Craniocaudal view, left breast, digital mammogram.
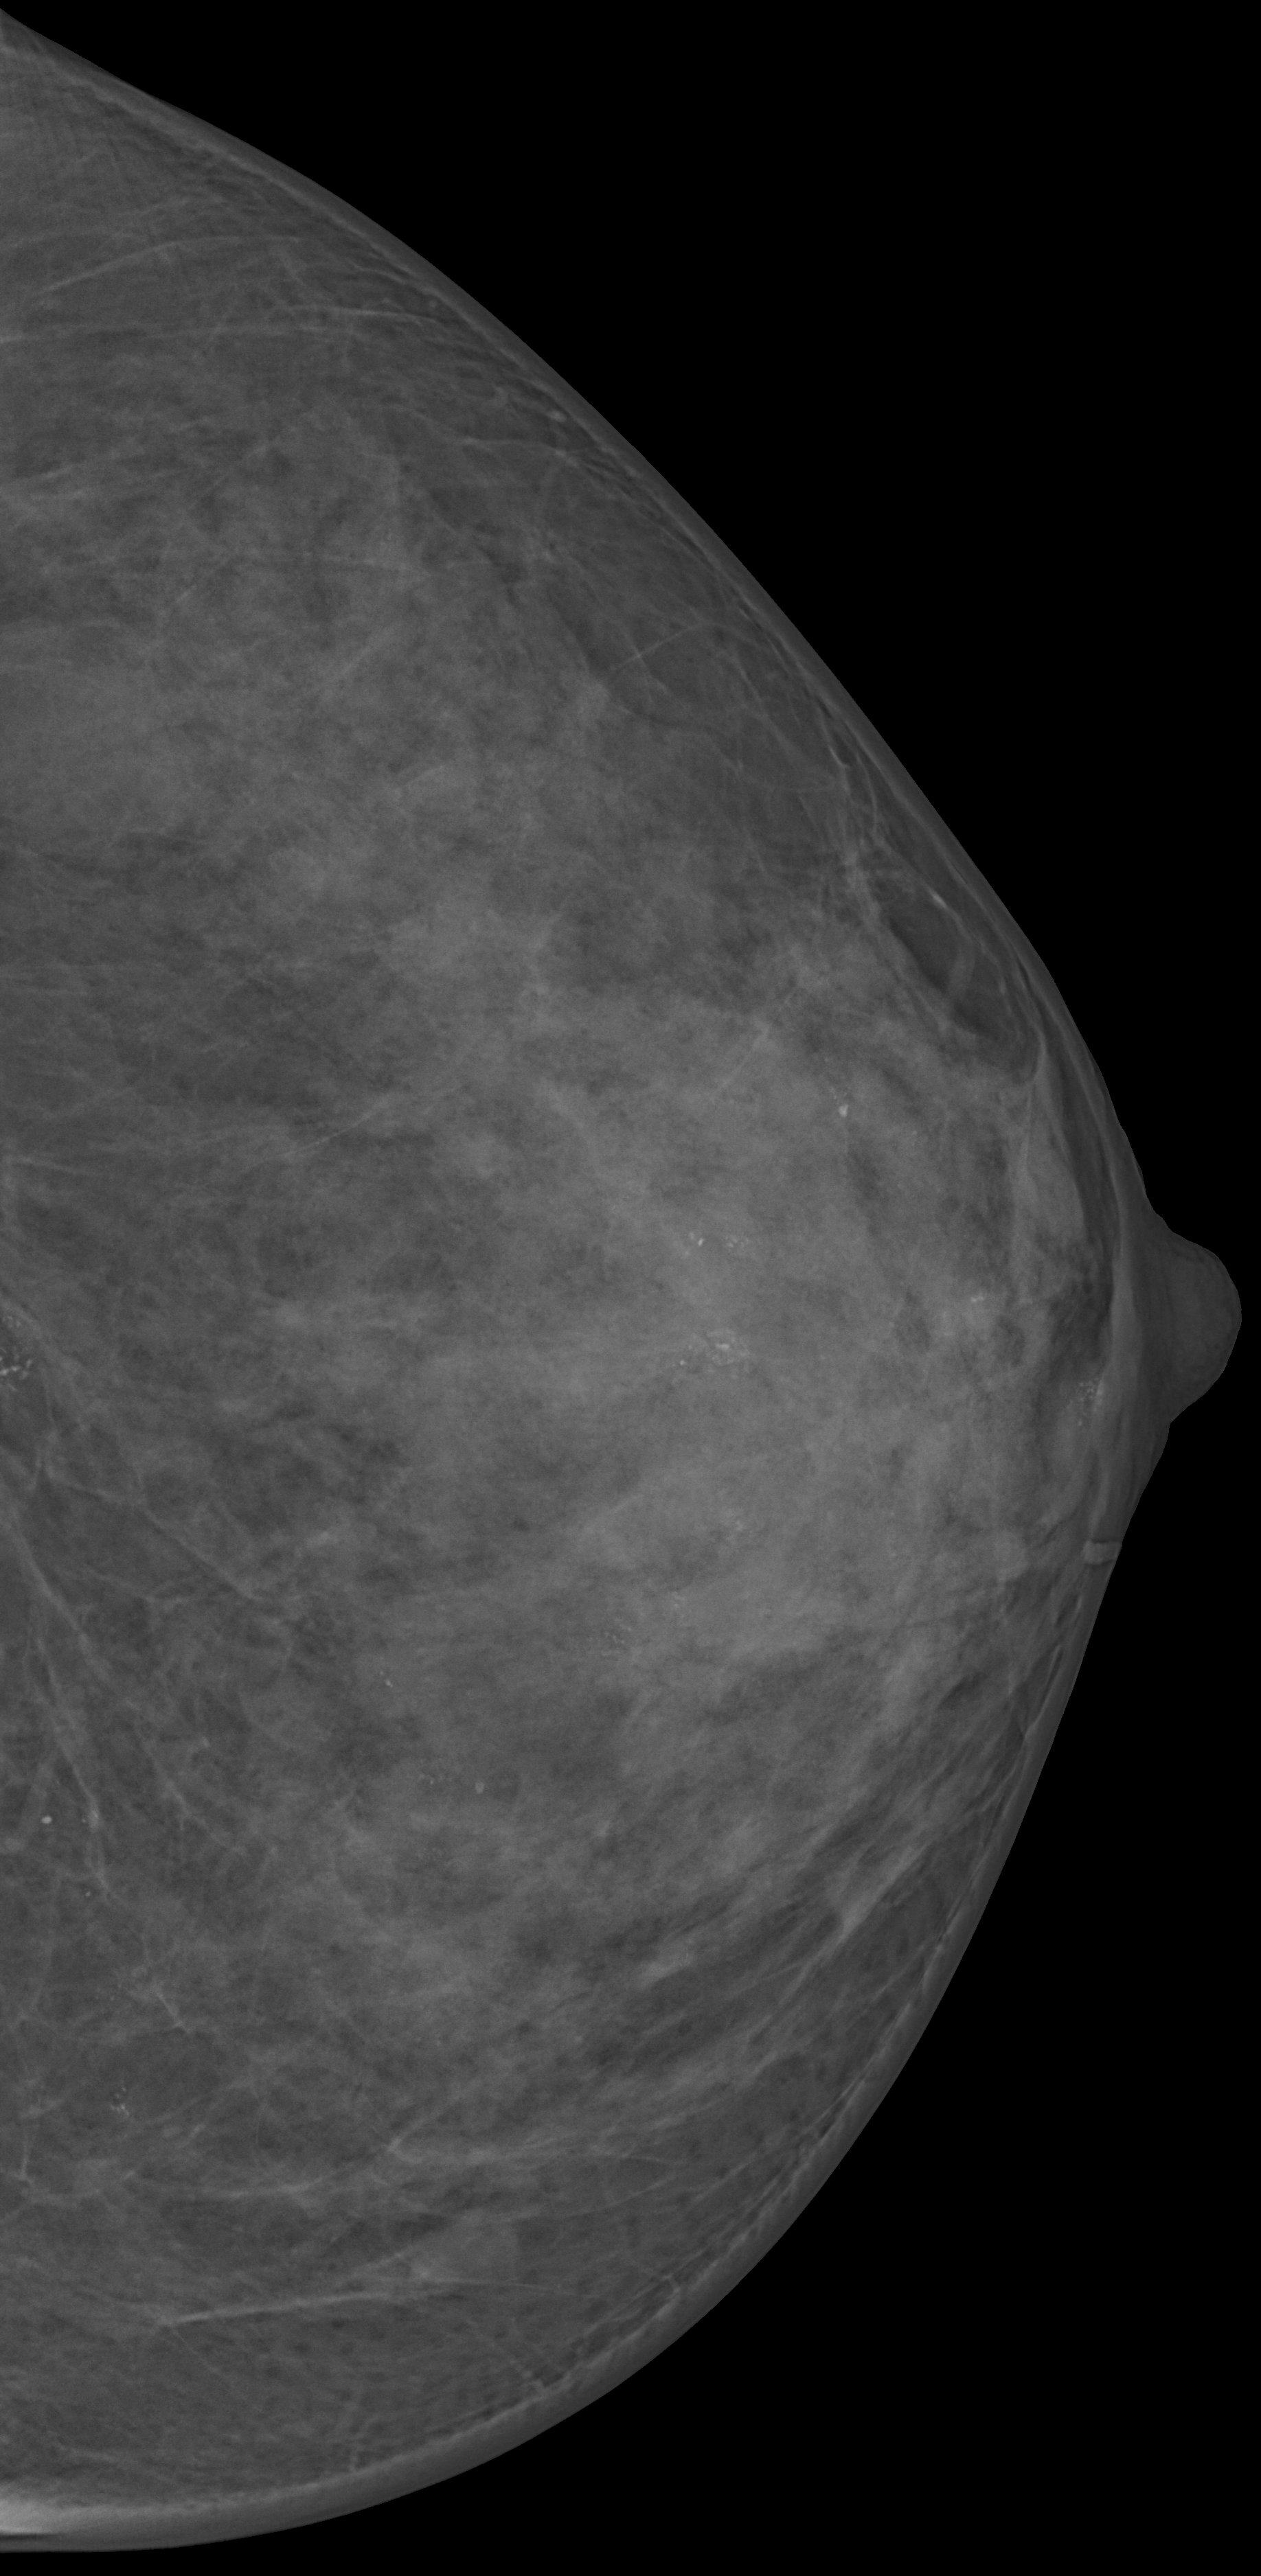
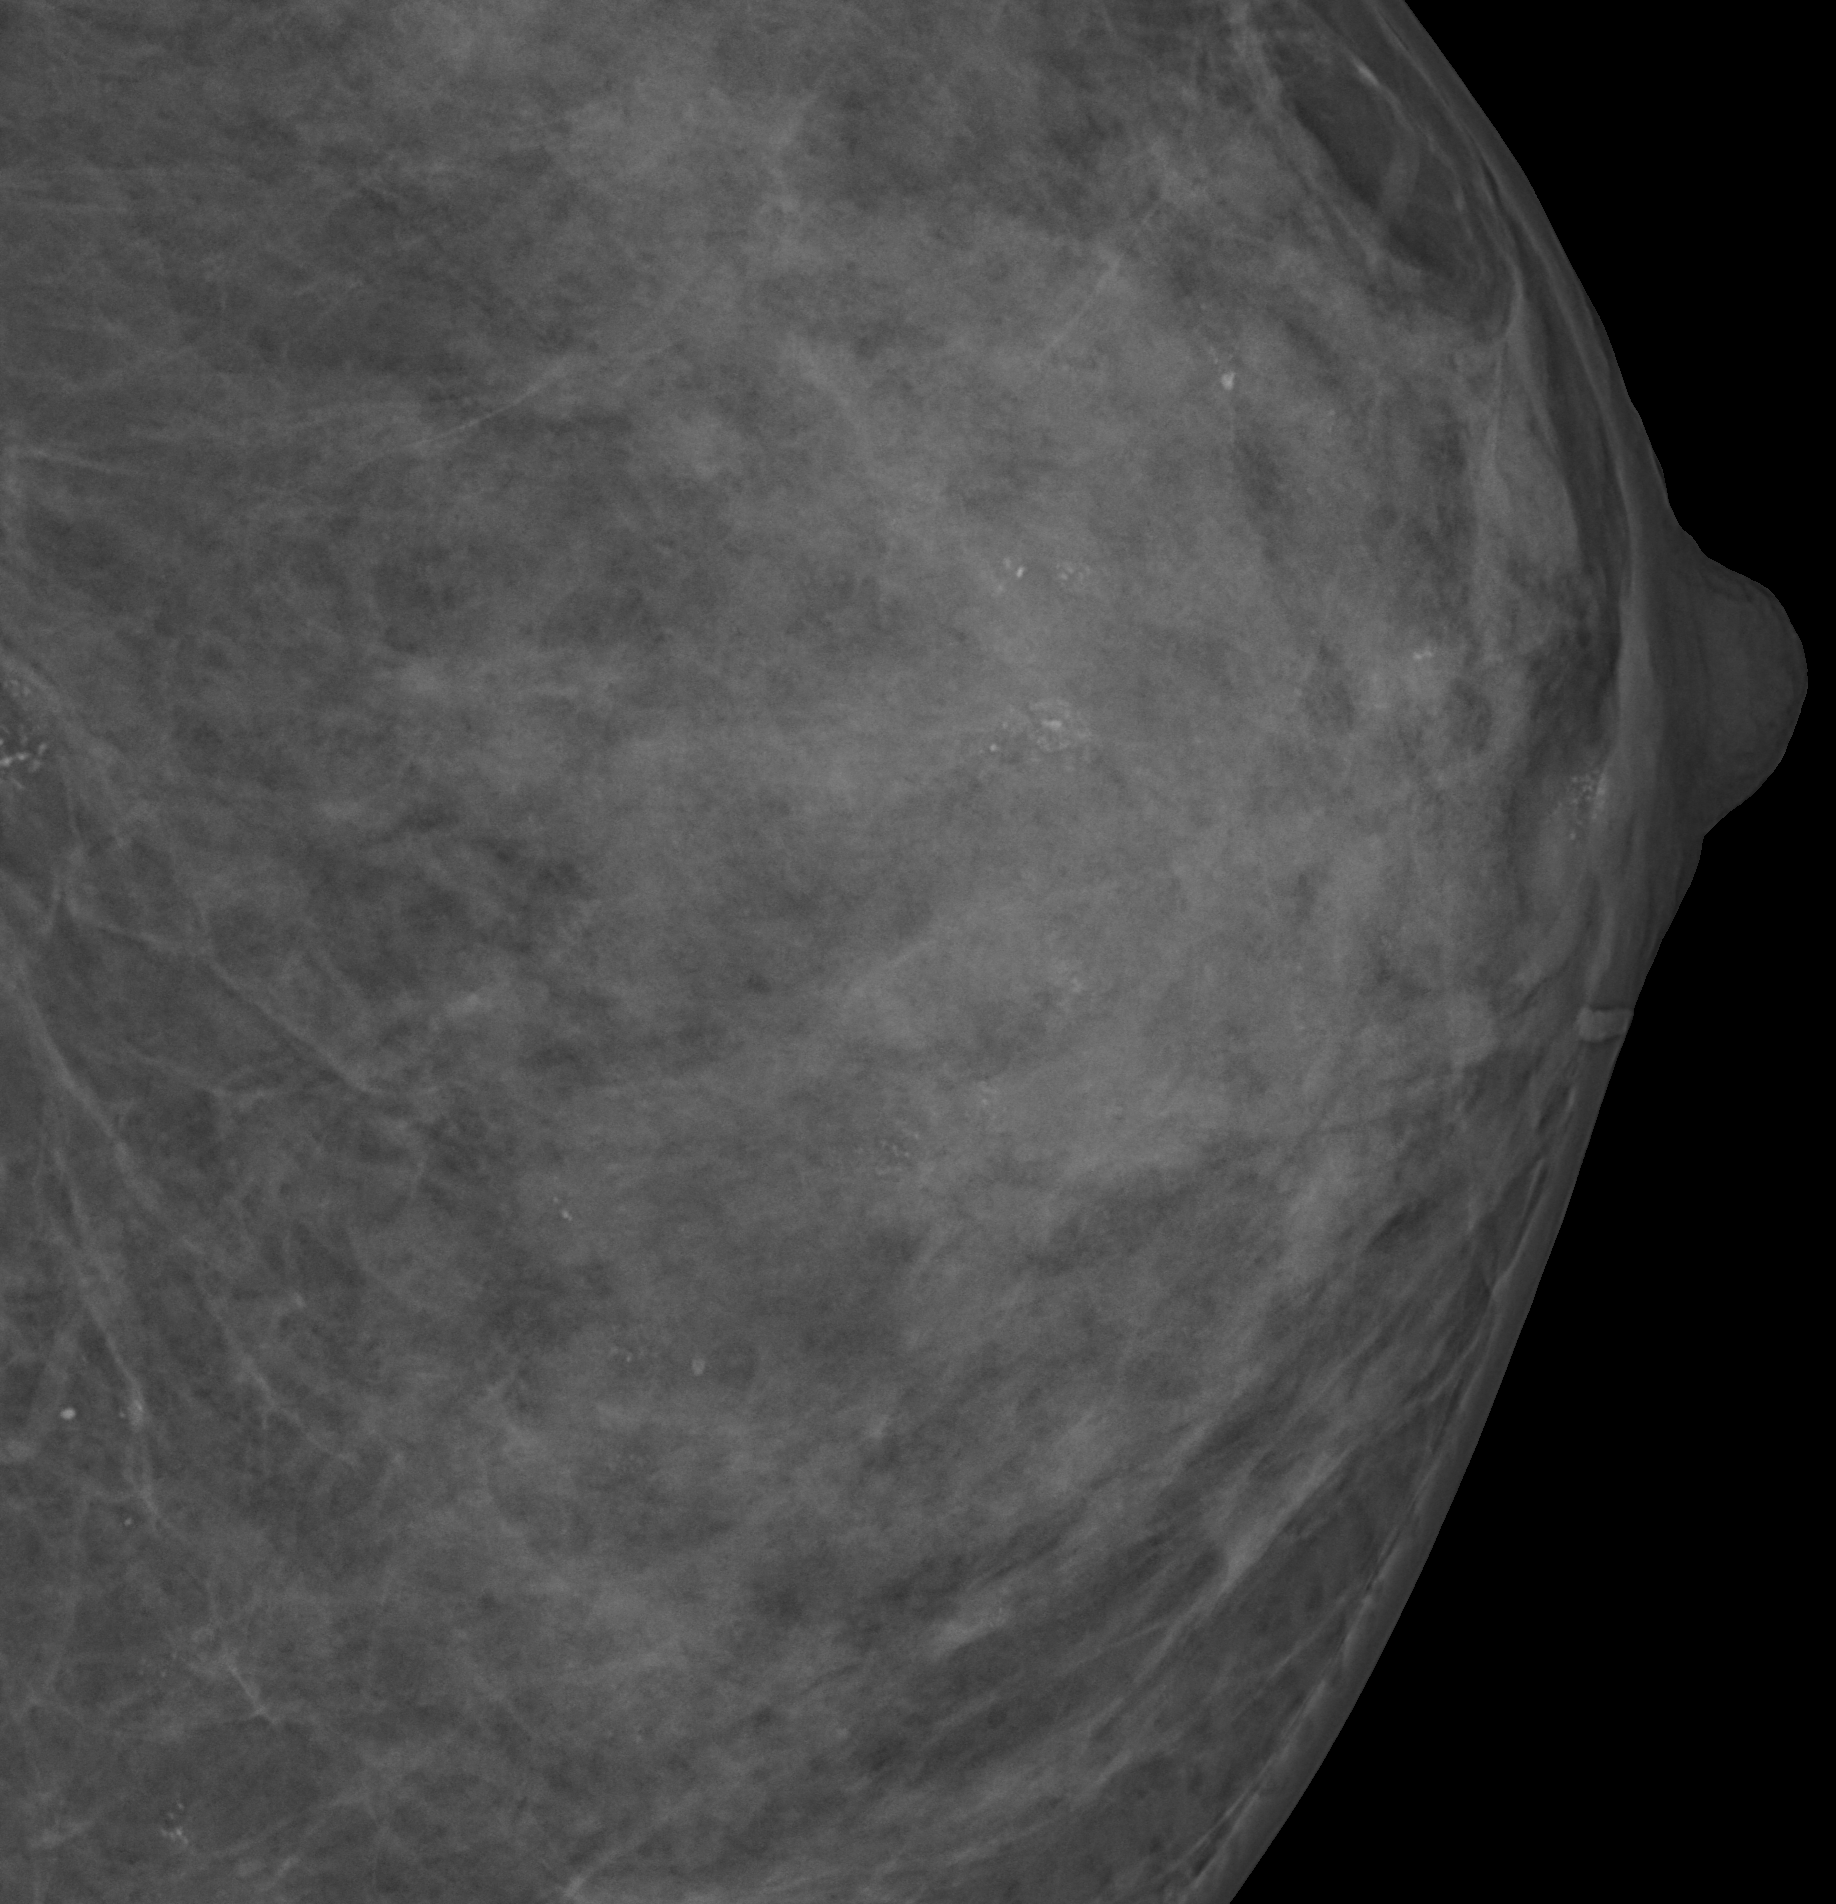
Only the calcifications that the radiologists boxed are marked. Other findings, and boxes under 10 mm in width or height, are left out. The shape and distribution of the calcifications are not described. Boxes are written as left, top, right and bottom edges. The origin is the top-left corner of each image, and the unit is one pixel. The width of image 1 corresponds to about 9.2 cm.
In image 1, one box marks microcalcifications, at (left=351, top=1068, right=1108, bottom=1843).
The box measures about 55 x 56 mm (width x height).
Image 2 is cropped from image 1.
The marked calcifications lie within (left=511, top=319, right=1613, bottom=1447) in image 2.